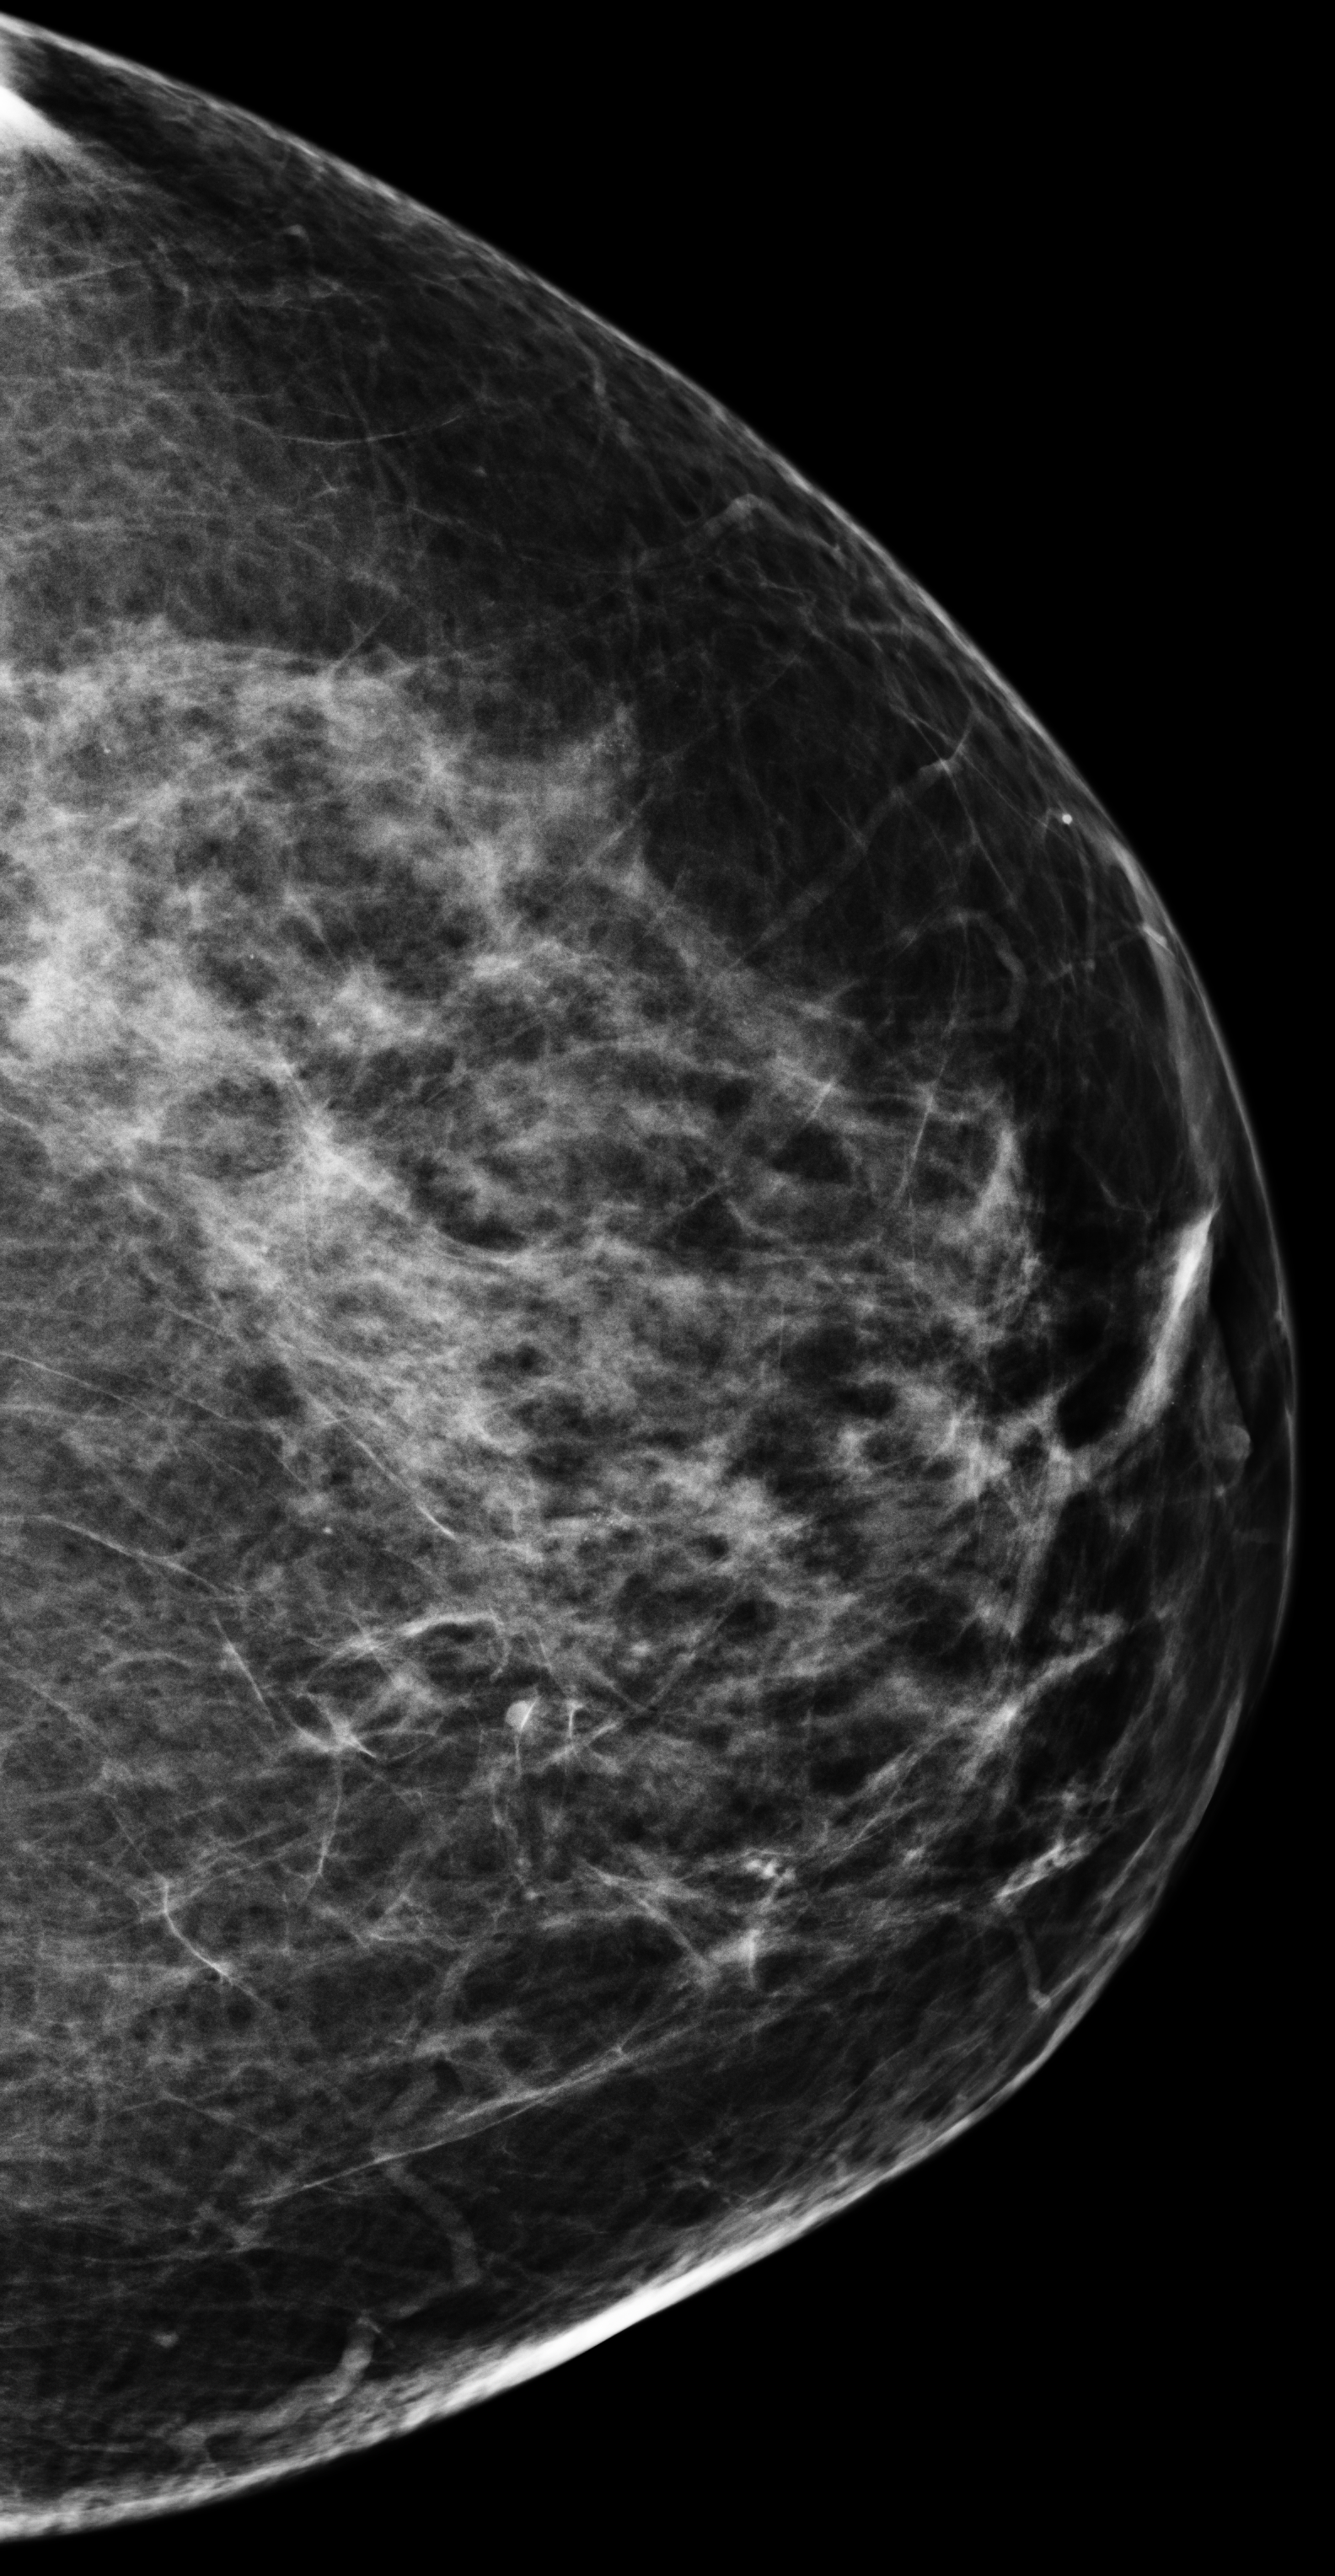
Left craniocaudal mammogram.
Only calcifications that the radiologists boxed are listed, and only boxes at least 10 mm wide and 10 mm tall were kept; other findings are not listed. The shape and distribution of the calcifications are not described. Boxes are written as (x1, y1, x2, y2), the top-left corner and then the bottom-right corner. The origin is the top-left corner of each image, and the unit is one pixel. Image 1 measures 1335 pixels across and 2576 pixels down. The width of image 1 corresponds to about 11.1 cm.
Microcalcifications are marked in image 1 (two boxes): (542, 668, 684, 823) and (556, 1472, 679, 1598).
Size of the boxes: about 12 x 13 mm and 10 x 11 mm (width x height).
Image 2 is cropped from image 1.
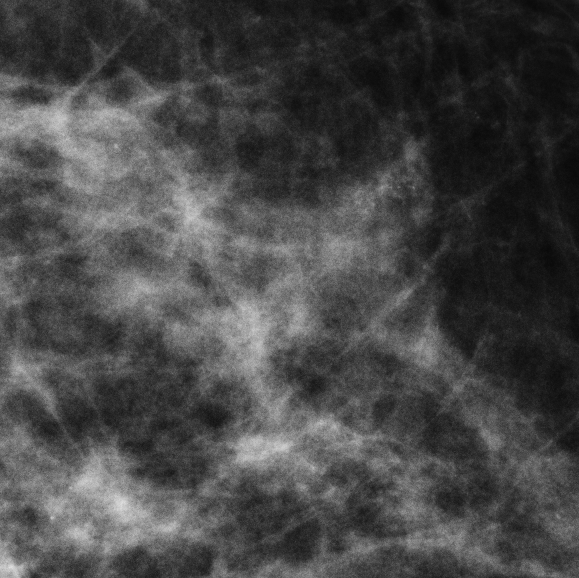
Within this crop (image 2) the box around the marked calcifications lies at (317, 95, 485, 279).
Image 2 contains the first of the boxes listed for image 1.
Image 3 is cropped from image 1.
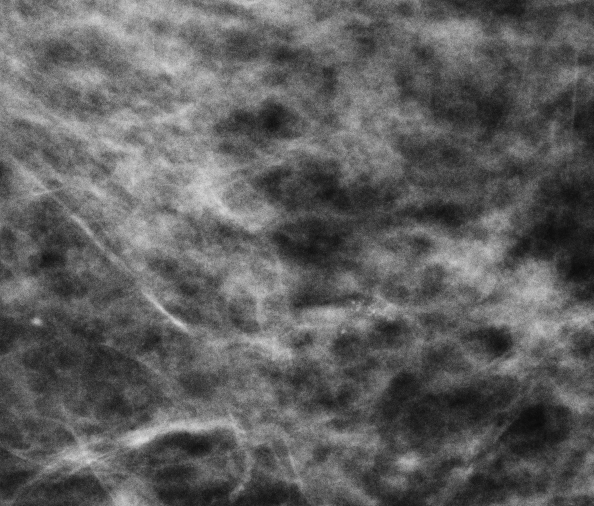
Marked in image 3: microcalcifications, at (308, 252, 454, 402).
Image 3 contains the second of the boxes listed for image 1.